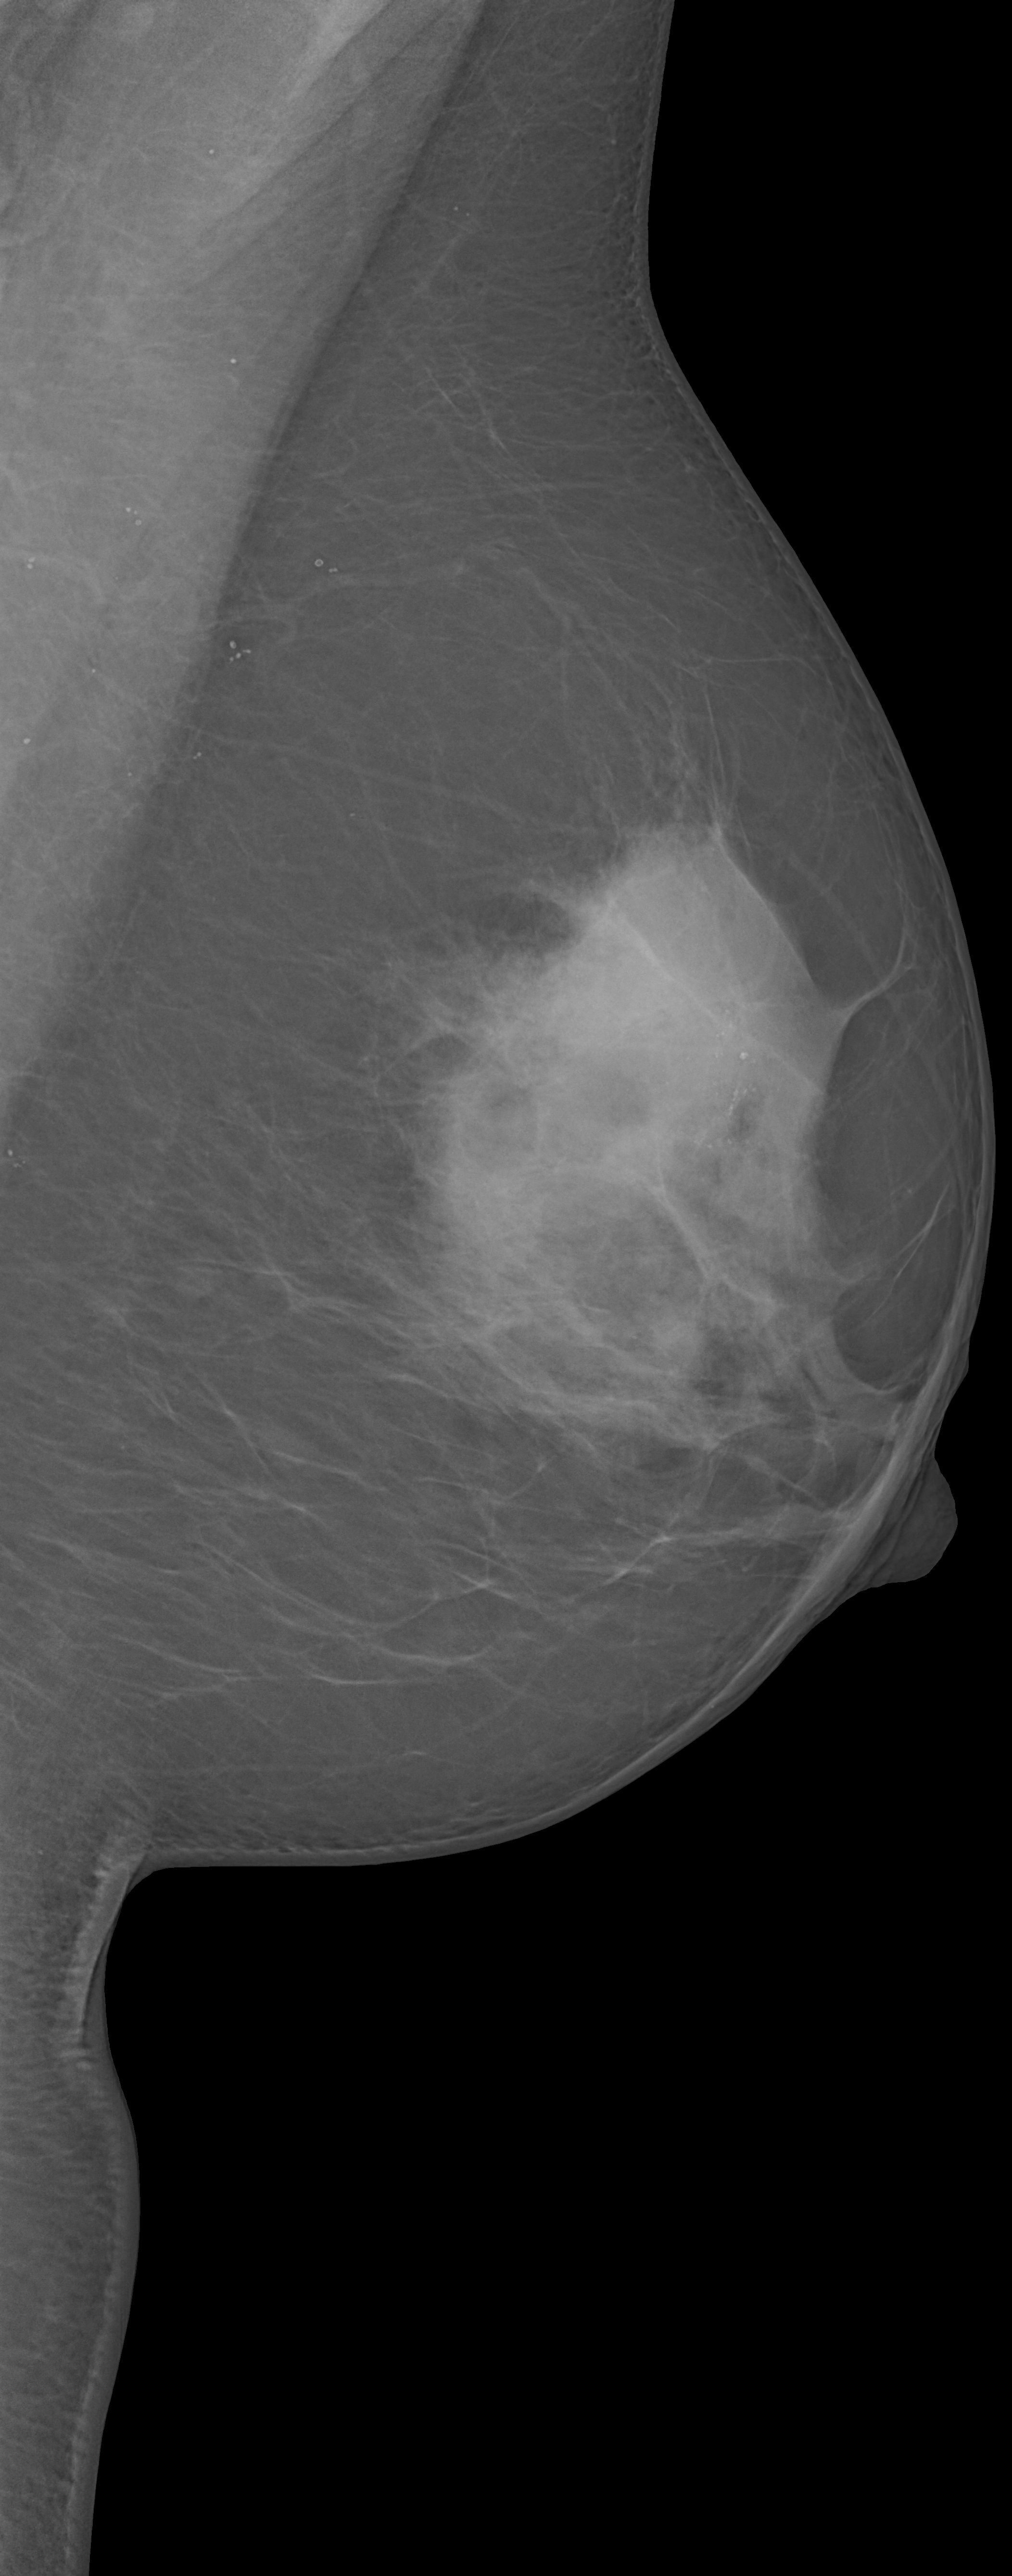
Mediolateral oblique view, left breast, digital mammogram.
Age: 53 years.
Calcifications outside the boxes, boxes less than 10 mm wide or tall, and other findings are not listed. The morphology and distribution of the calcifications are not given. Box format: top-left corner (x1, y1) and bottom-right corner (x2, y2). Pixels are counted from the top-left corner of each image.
Microcalcifications are marked in image 1 (one box): {"x1": 682, "y1": 1010, "x2": 783, "y2": 1169}.
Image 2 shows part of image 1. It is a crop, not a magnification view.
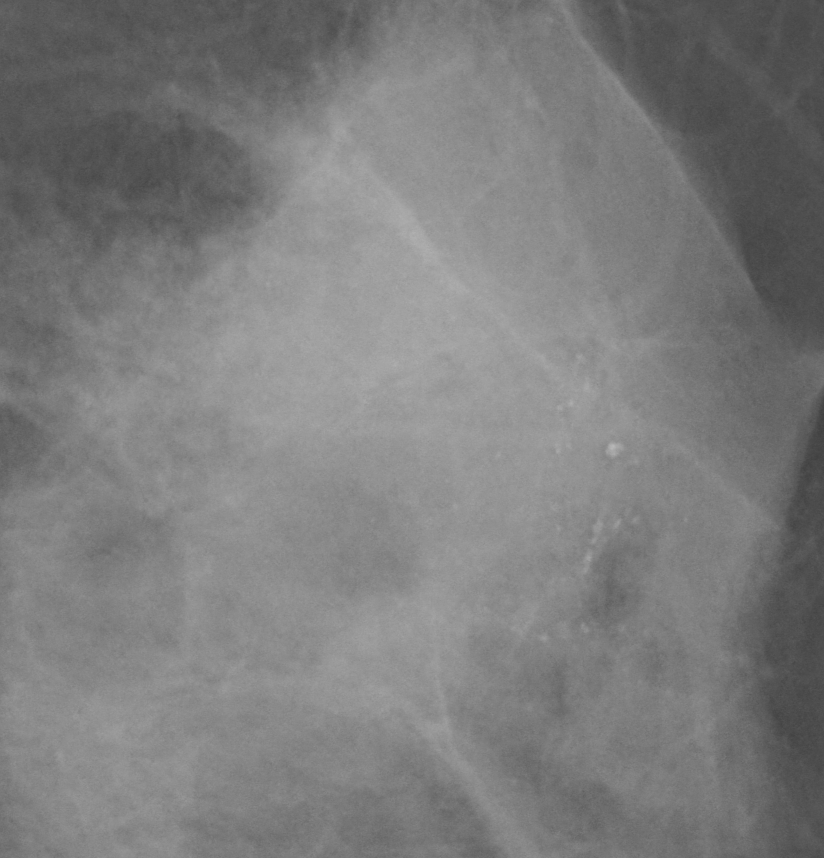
The radiologists marked microcalcifications in image 2: {"x1": 486, "y1": 355, "x2": 695, "y2": 686}.